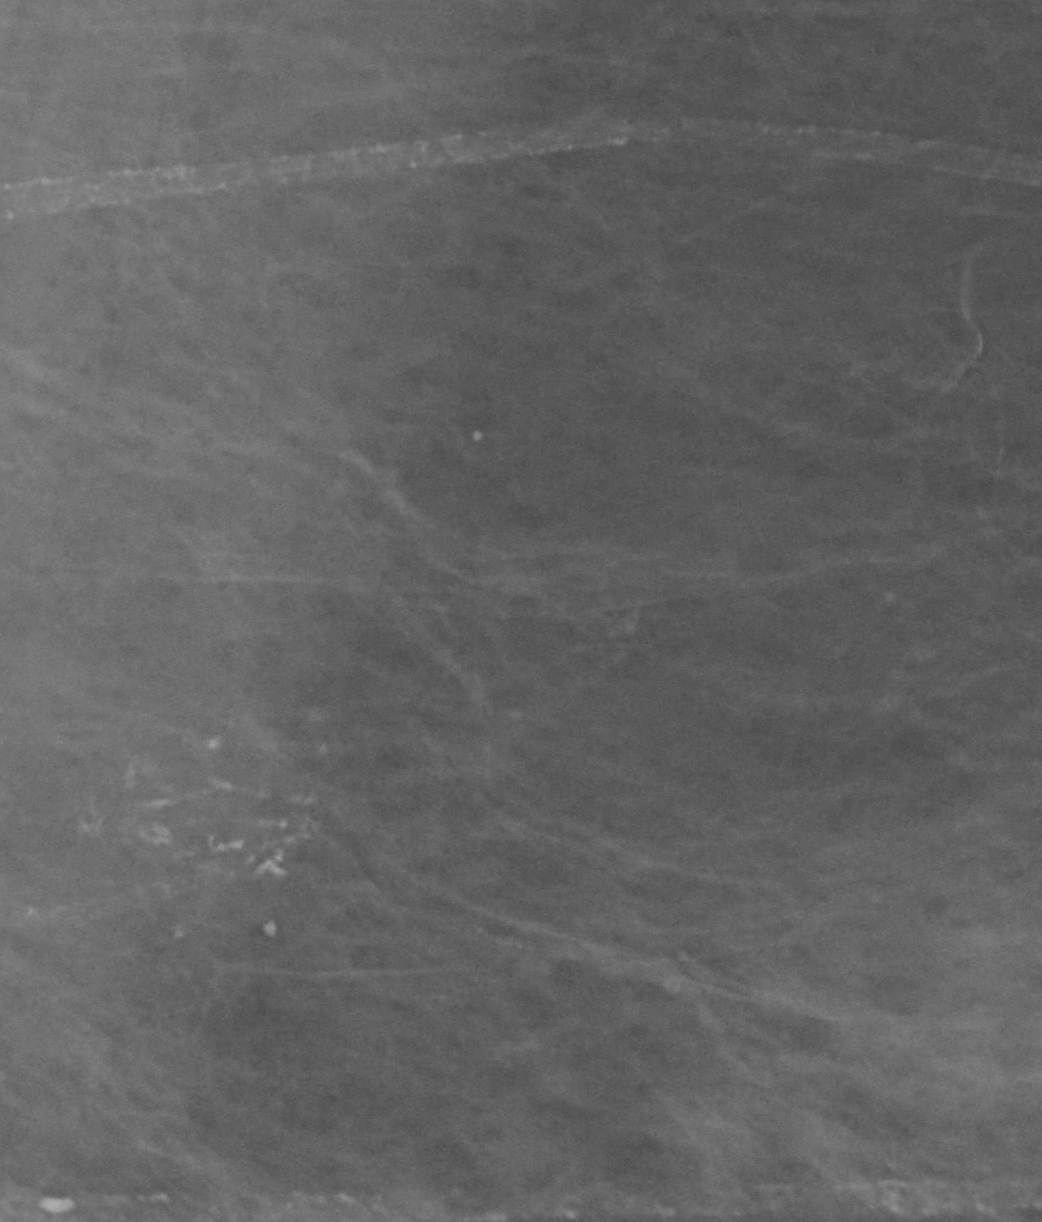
This image is cropped from a mammogram.
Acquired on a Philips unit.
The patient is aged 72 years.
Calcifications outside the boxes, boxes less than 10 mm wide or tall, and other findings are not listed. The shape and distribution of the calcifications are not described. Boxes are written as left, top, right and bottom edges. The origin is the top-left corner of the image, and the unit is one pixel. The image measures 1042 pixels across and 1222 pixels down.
Marked: calcifications, at {"left": 48, "top": 711, "right": 346, "bottom": 943}.